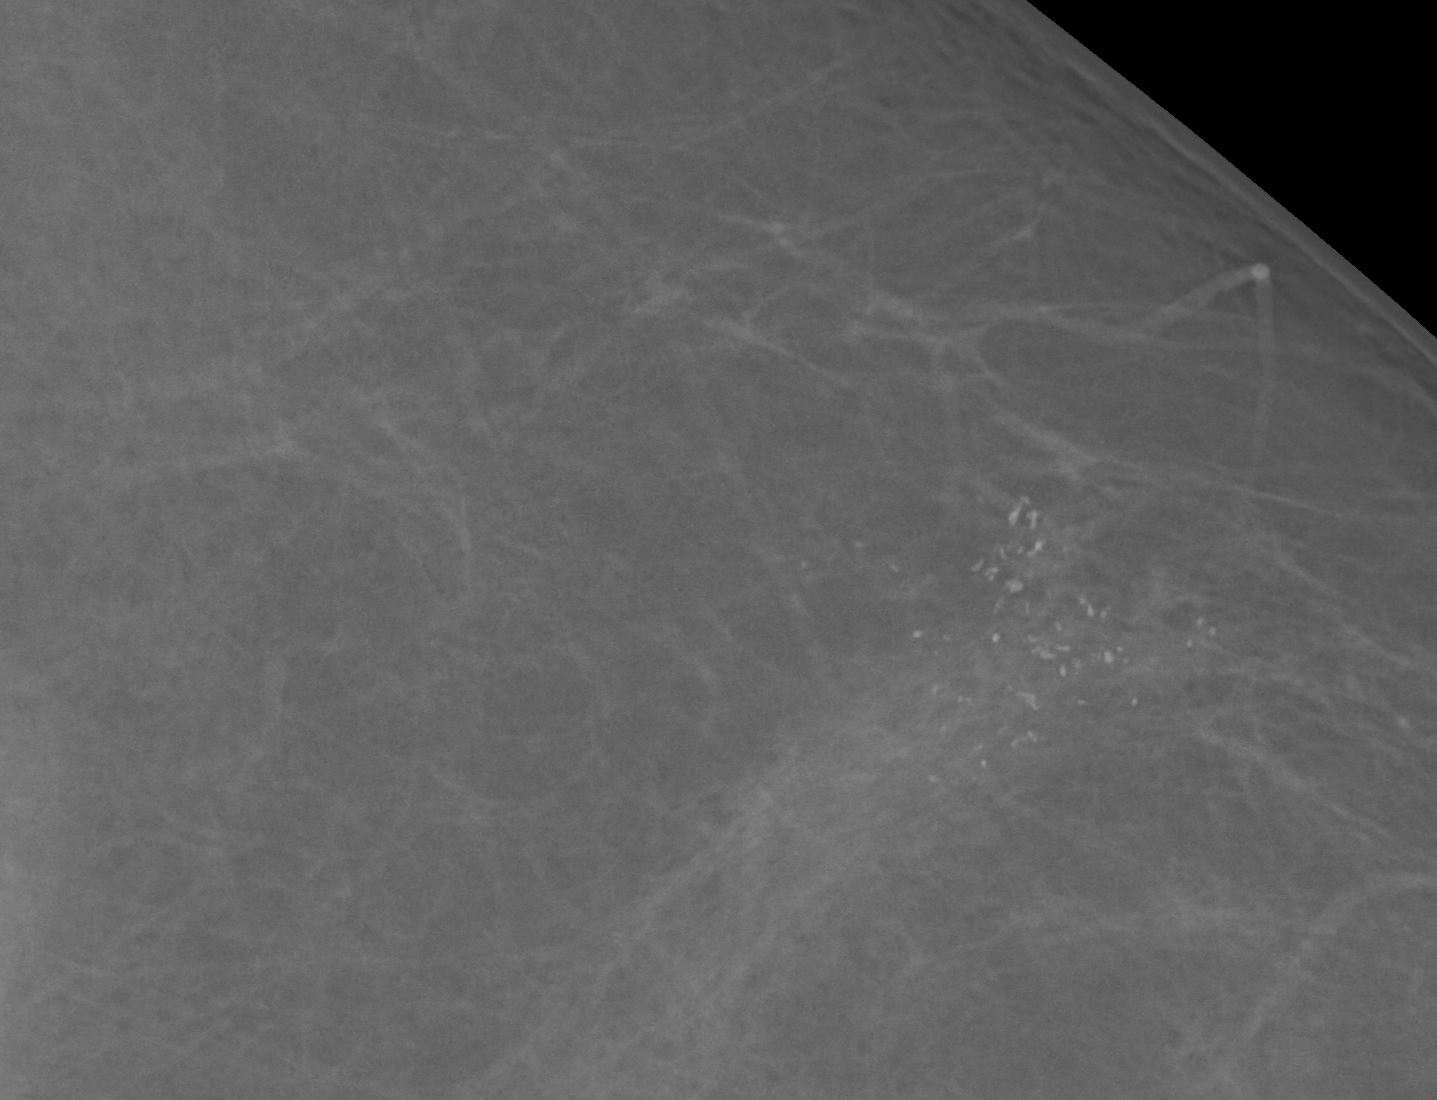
This image is cropped from a mammogram.
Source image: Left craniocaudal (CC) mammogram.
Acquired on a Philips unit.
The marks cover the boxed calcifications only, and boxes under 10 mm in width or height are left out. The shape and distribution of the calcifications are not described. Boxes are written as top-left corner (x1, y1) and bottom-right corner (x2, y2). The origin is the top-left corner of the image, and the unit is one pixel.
{"finding": "microcalcifications", "boxes": [{"x1": 776, "y1": 473, "x2": 1227, "y2": 823}]}